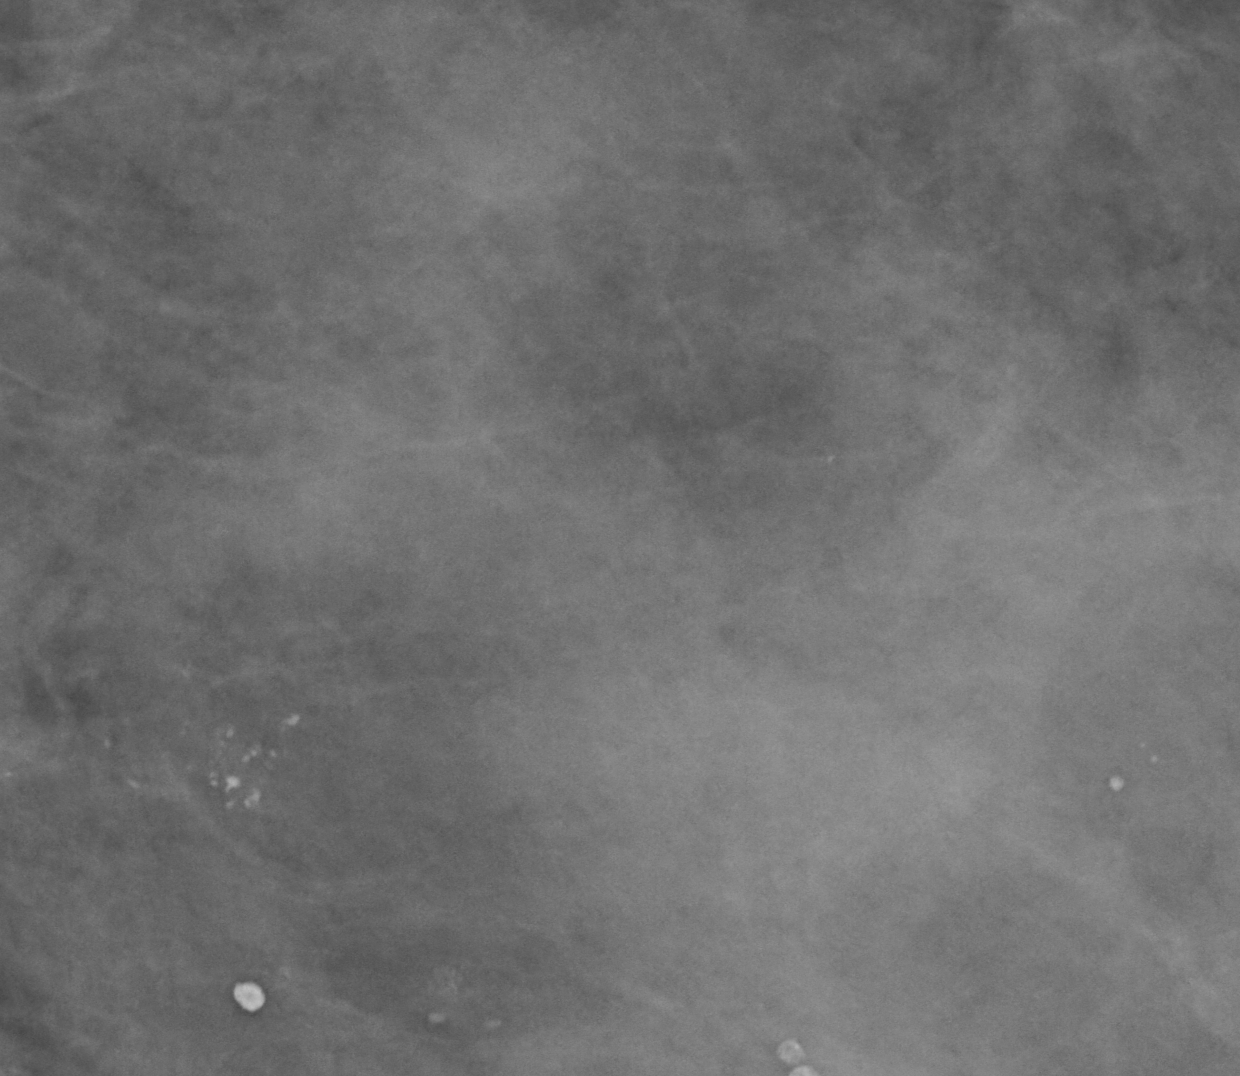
Part of a mammogram, cropped from the full view.
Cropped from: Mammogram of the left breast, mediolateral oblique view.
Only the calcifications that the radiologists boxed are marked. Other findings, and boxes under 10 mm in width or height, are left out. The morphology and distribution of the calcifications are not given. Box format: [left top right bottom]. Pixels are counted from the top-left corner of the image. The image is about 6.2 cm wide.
Marked: microcalcifications, at [41 642 320 872].
Size of the box: about 14 x 12 mm (width x height).